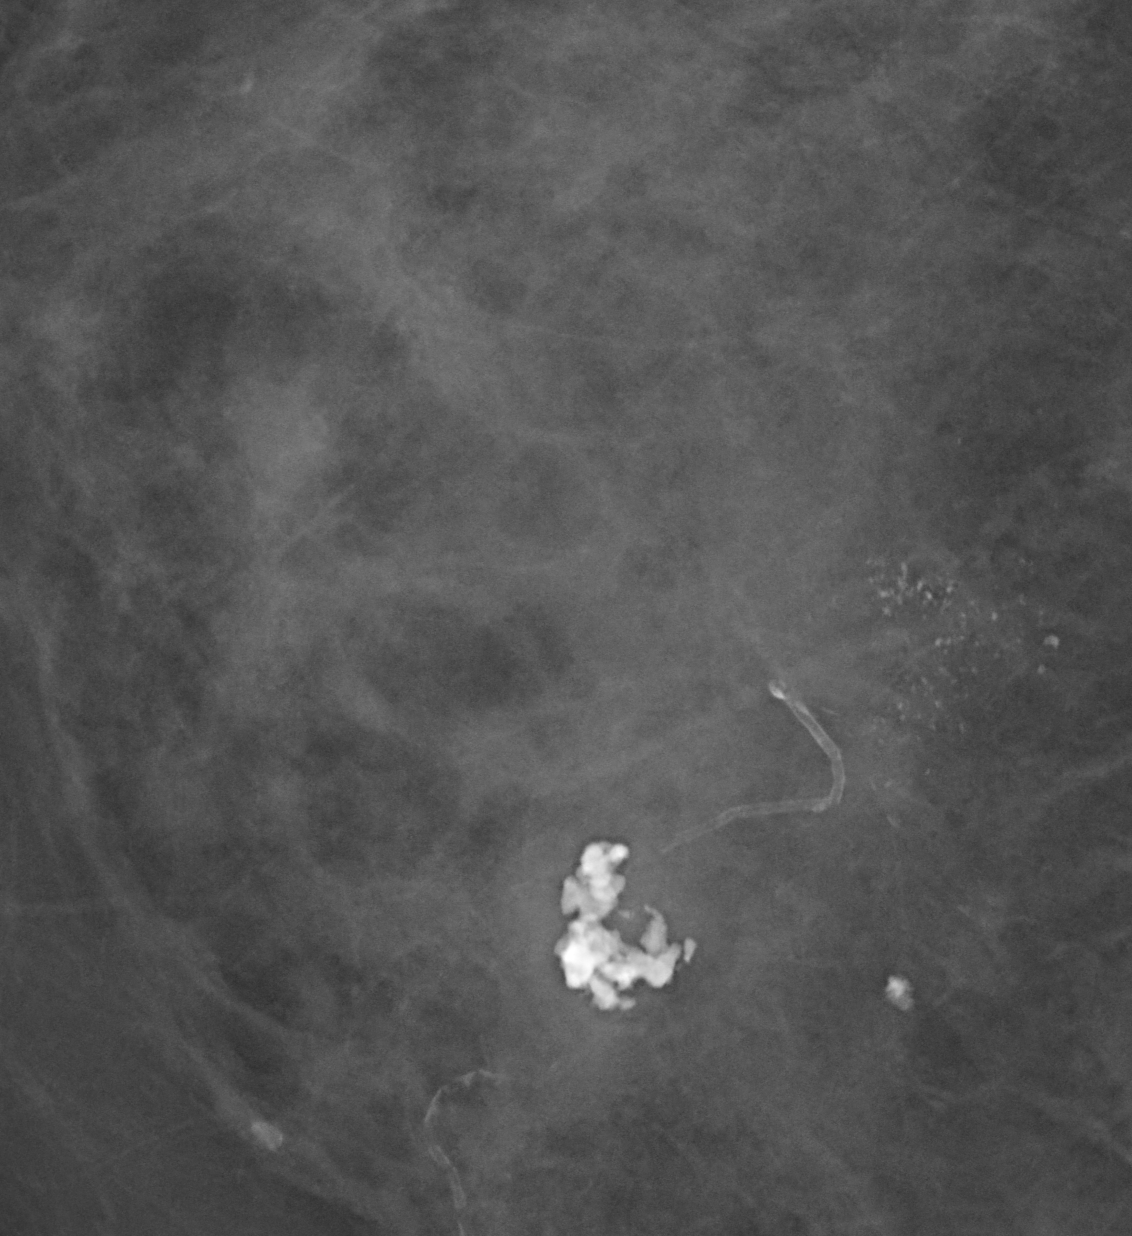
Close-up crop from a mammogram.
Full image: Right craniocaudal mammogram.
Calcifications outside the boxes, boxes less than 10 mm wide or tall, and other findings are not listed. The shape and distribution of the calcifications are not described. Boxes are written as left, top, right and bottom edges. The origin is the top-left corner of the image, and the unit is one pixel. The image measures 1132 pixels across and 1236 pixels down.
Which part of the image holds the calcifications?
Calcifications are marked (one box): {"left": 812, "top": 535, "right": 1083, "bottom": 852}.